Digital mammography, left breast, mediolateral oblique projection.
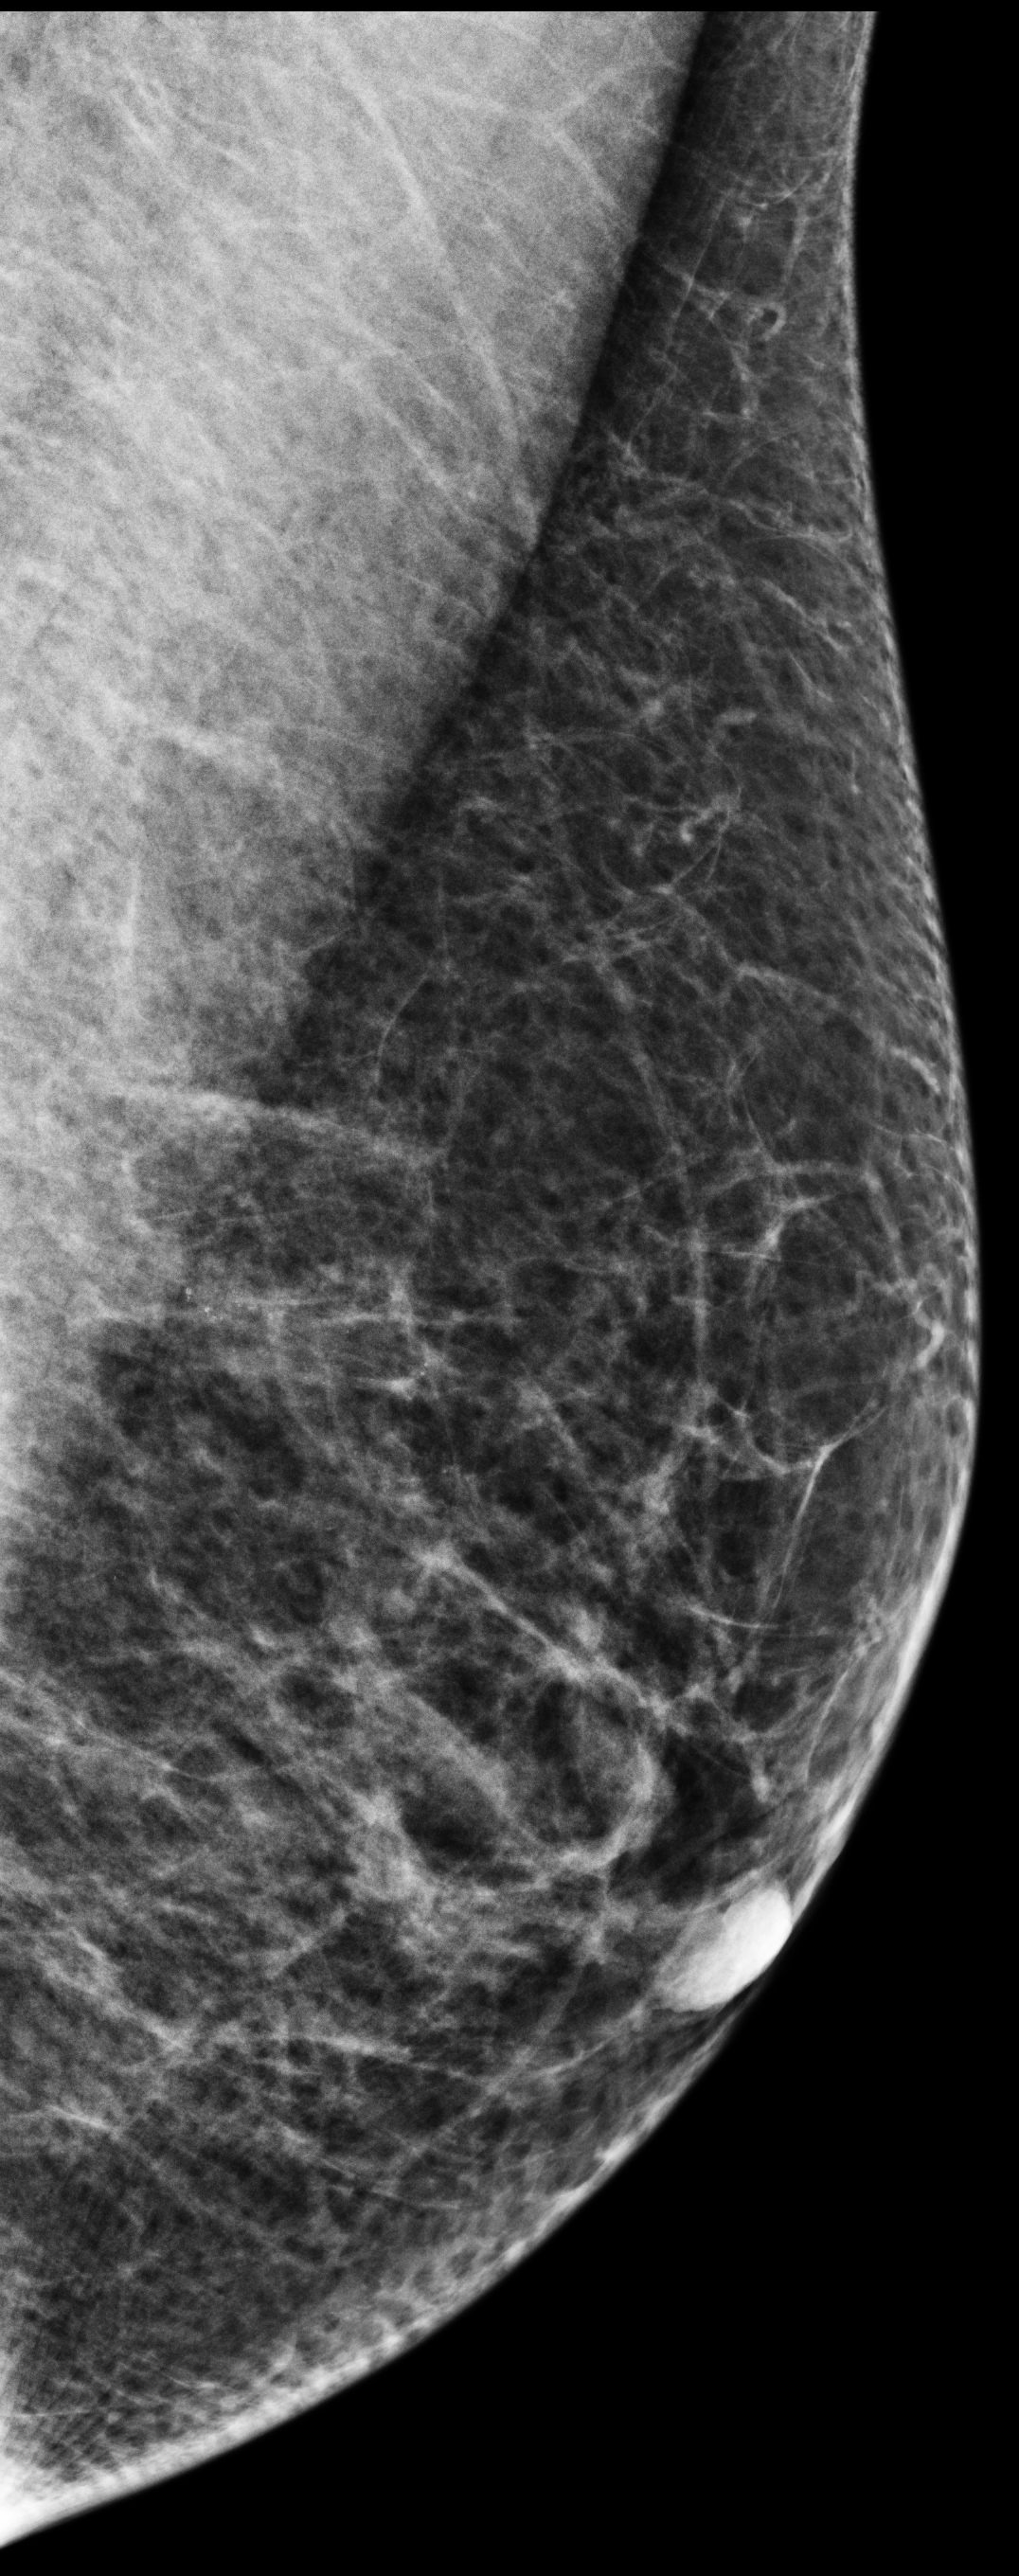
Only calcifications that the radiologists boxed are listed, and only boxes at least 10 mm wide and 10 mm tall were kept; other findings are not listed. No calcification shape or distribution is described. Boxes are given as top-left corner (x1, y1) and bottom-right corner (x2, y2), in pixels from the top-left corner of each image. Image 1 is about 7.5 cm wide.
Microcalcifications are marked in image 1 (one box): {"x1": 148, "y1": 1254, "x2": 445, "y2": 1394}.
The box measures about 22 x 10 mm (width x height).
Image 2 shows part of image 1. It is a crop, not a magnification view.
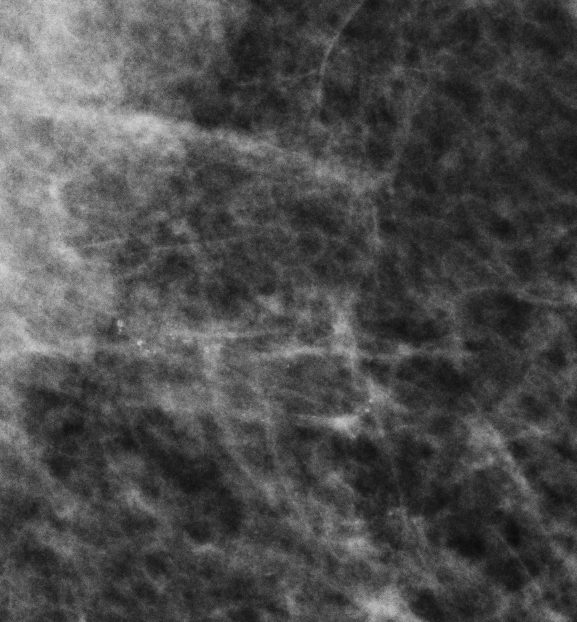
Microcalcifications are marked in image 2 (one box): {"x1": 77, "y1": 284, "x2": 391, "y2": 432}.